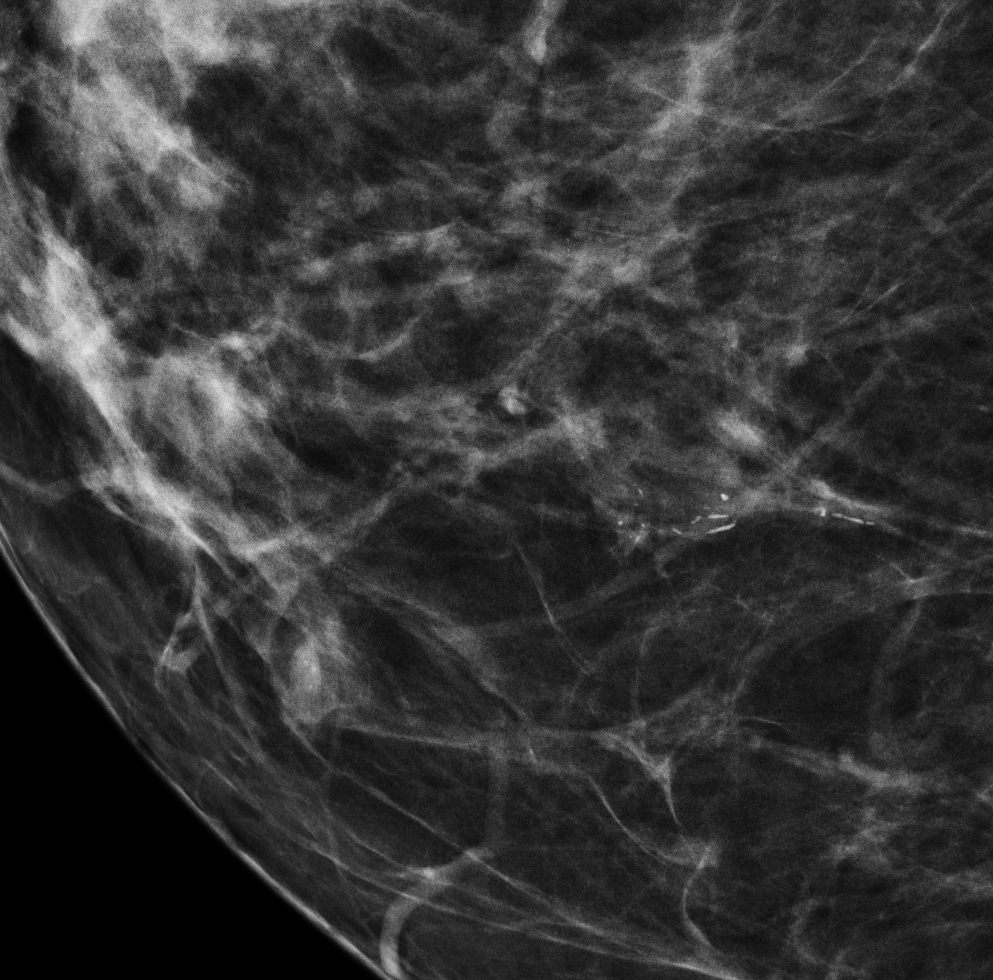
Part of a mammogram, cropped from the full view.
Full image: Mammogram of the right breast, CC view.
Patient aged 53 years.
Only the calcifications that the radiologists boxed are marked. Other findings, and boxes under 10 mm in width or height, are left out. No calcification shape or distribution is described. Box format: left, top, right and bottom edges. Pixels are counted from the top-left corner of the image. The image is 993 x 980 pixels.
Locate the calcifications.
Marked: microcalcifications, at (left=567, top=424, right=904, bottom=571).